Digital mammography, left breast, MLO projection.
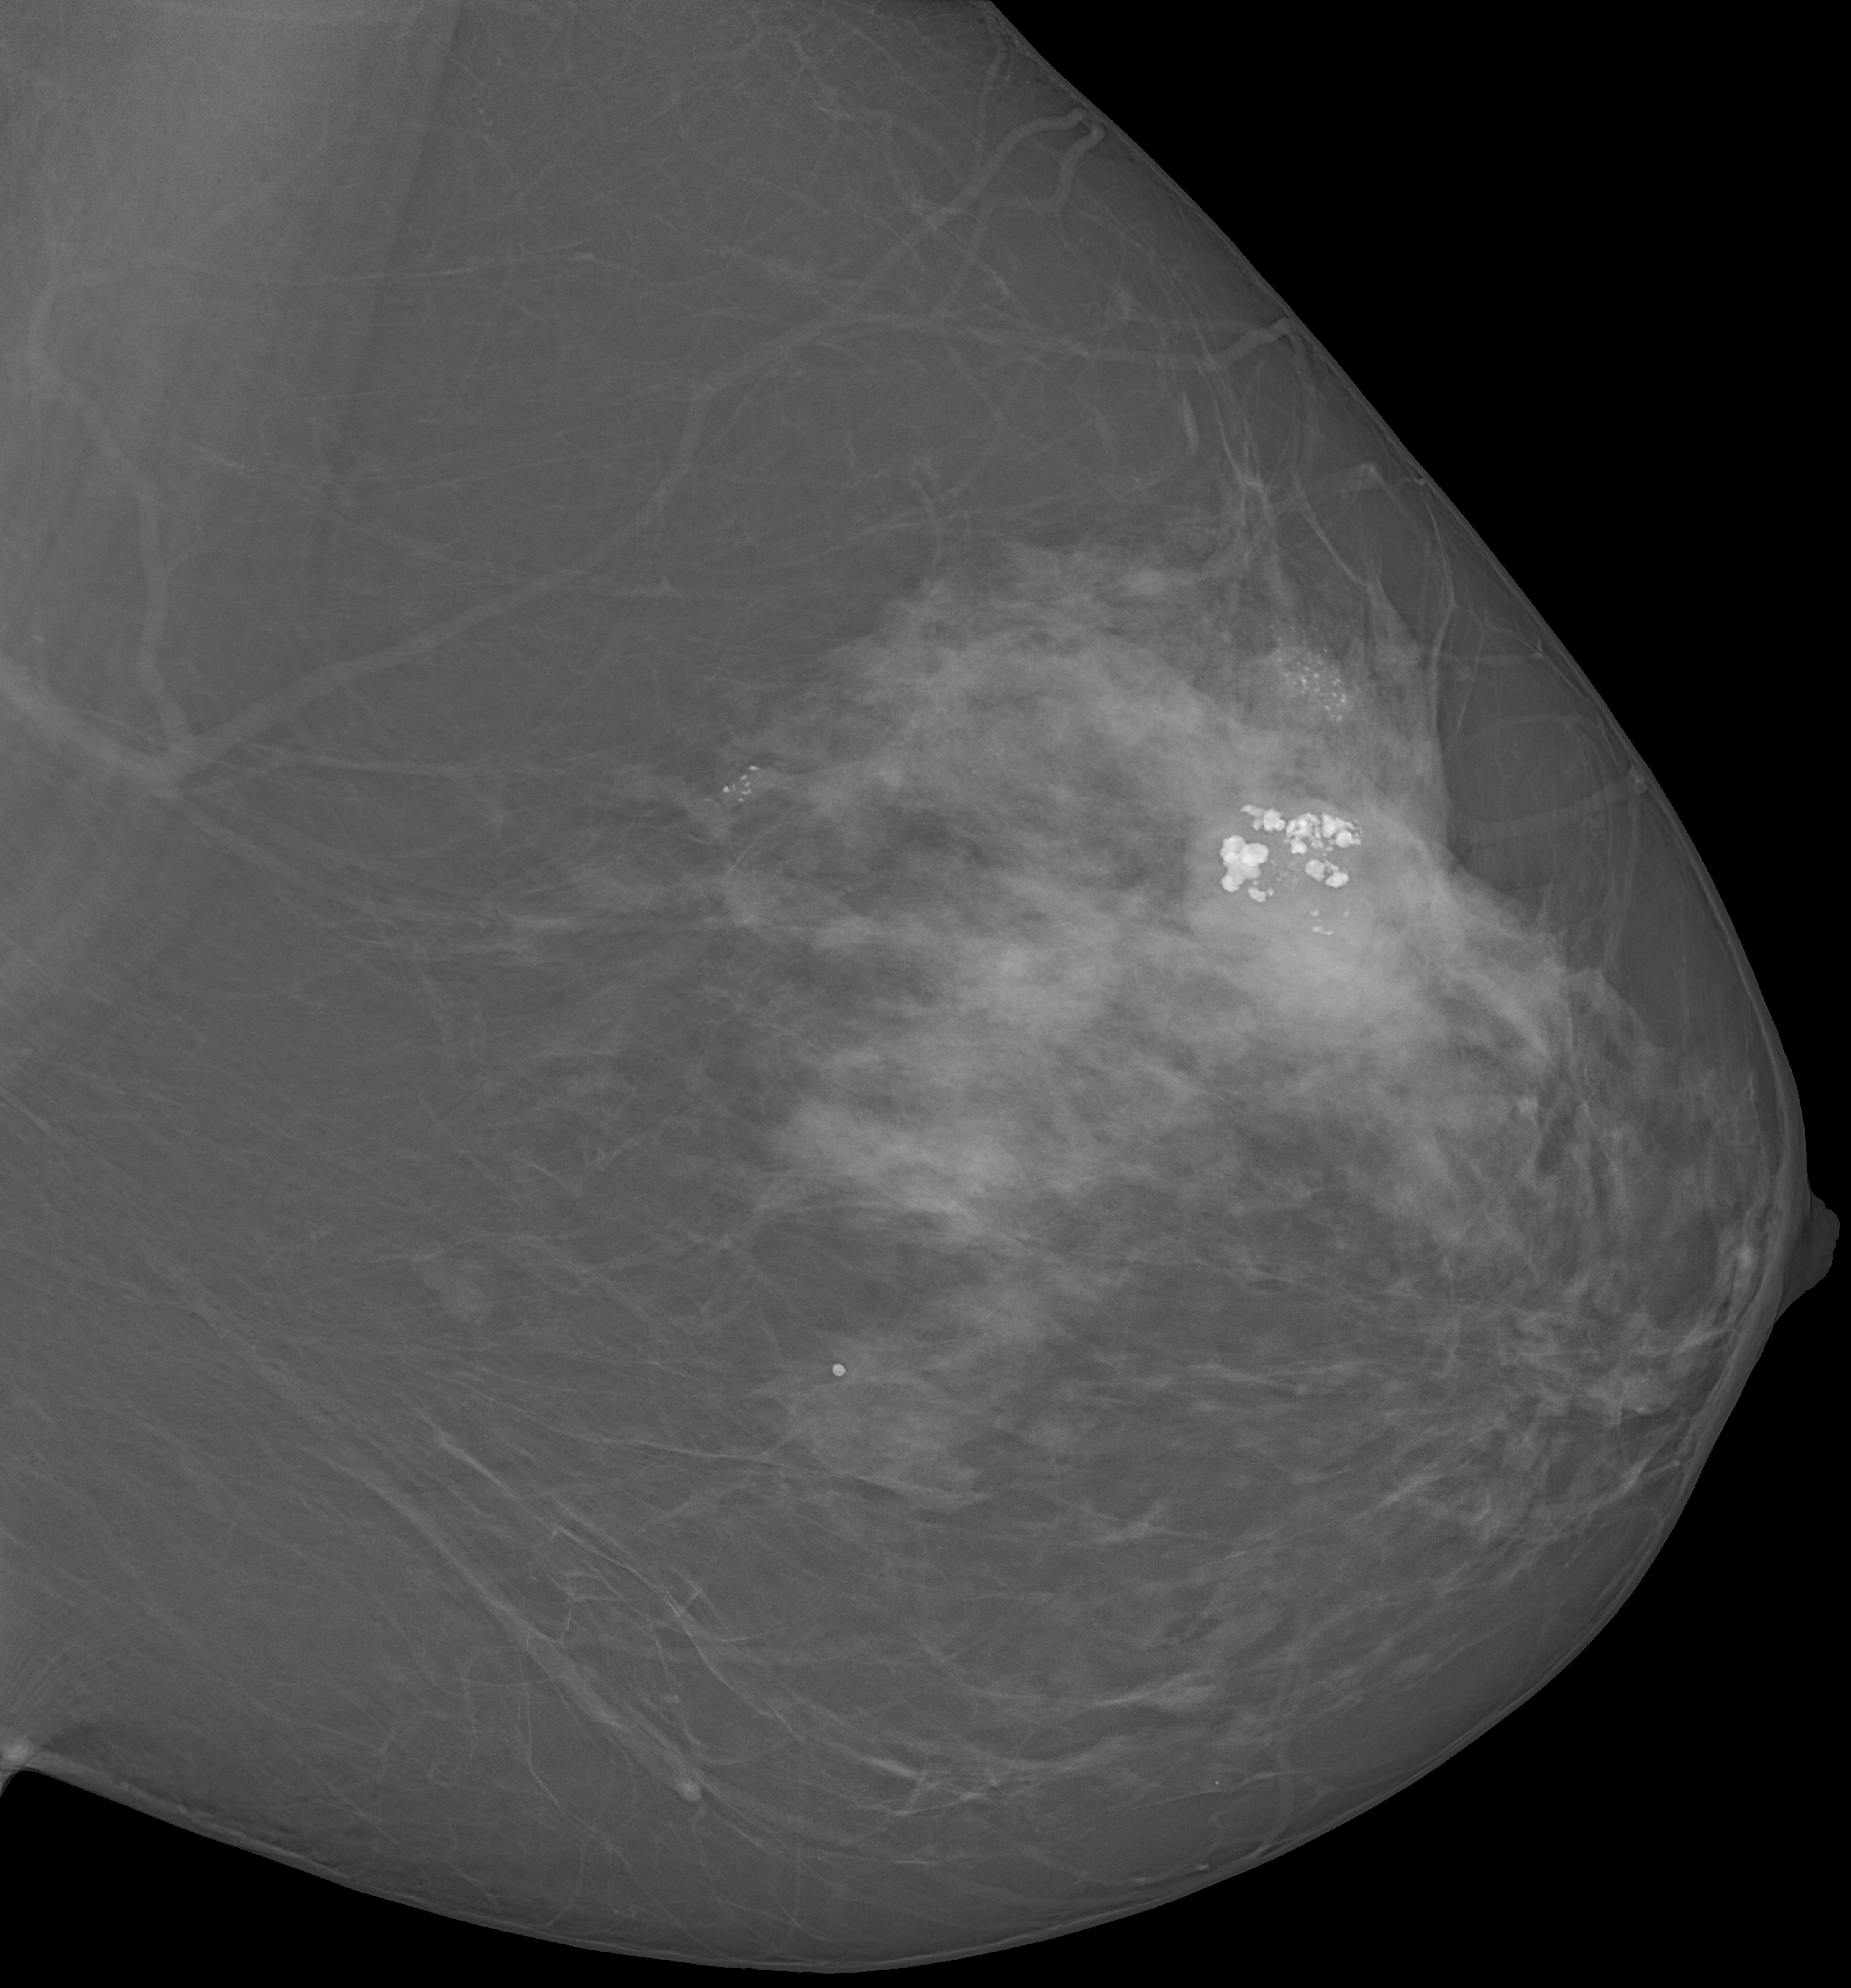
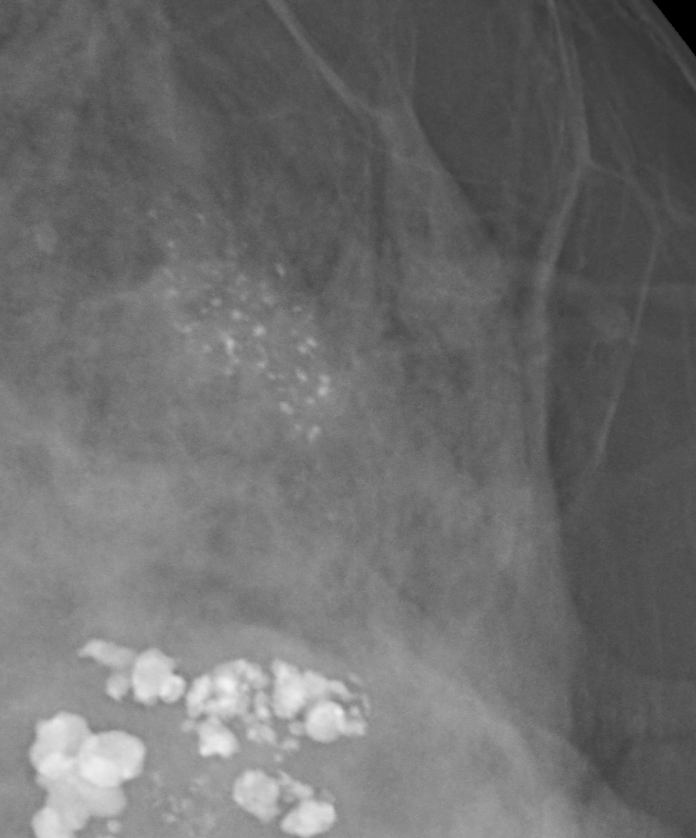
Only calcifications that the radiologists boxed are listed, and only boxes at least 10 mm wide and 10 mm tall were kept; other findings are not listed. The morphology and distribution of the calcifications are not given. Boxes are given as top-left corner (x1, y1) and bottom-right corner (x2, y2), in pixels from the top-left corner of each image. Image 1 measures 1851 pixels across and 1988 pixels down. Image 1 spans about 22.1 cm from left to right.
Marked calcifications in image 1: (x1=1248, y1=624, x2=1368, y2=750)
Box size (width x height): about 14 x 15 mm
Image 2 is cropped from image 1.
Marked calcifications in image 2: (x1=96, y1=207, x2=382, y2=509)